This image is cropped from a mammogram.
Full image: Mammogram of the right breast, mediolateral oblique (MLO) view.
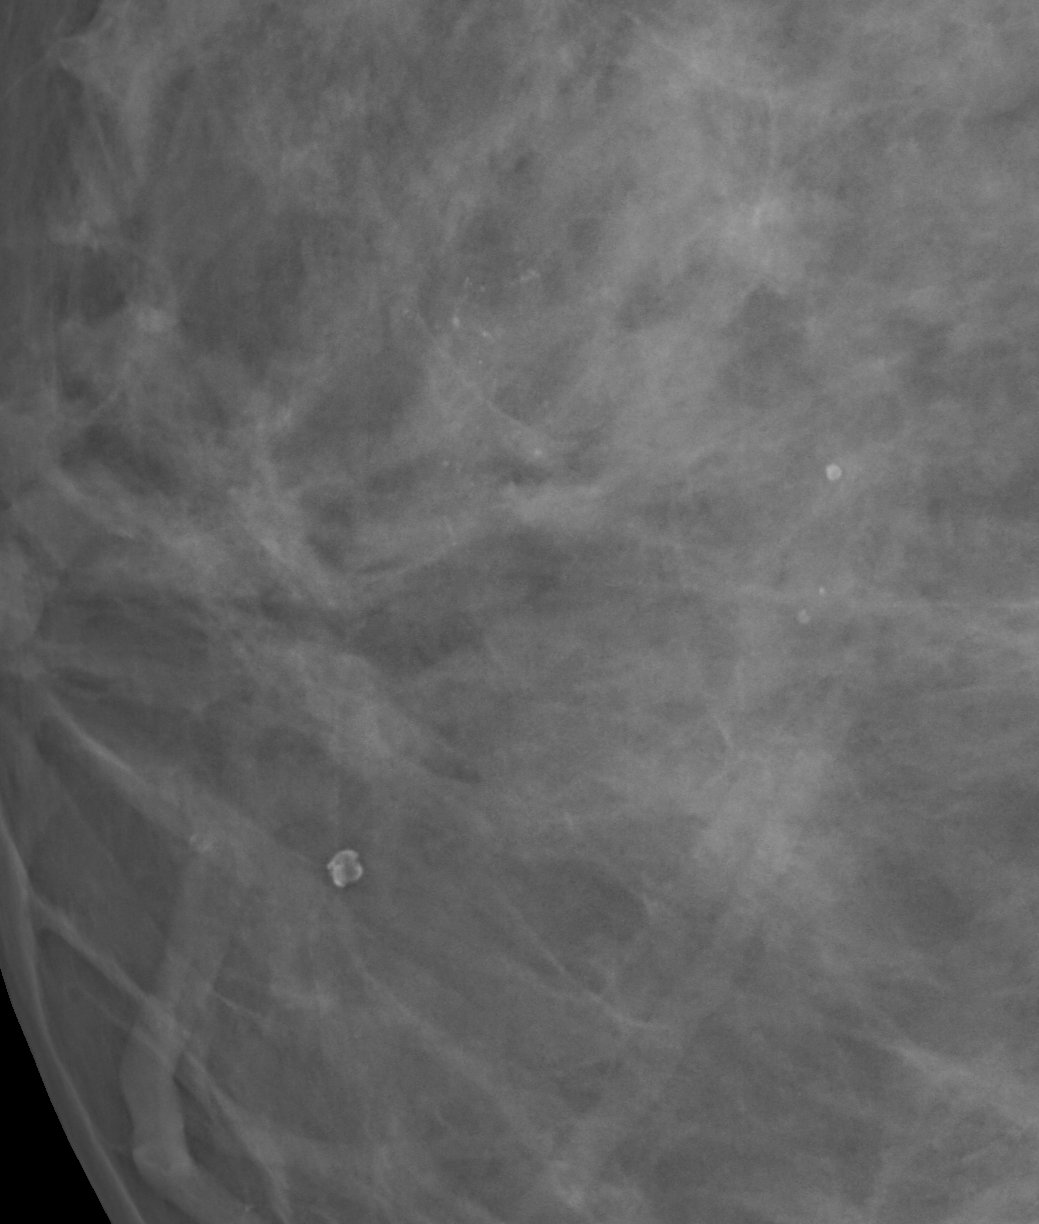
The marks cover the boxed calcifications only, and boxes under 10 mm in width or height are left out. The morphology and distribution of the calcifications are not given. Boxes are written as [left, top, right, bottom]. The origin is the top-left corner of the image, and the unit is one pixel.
Calcifications are marked (one box): [359, 251, 603, 525].